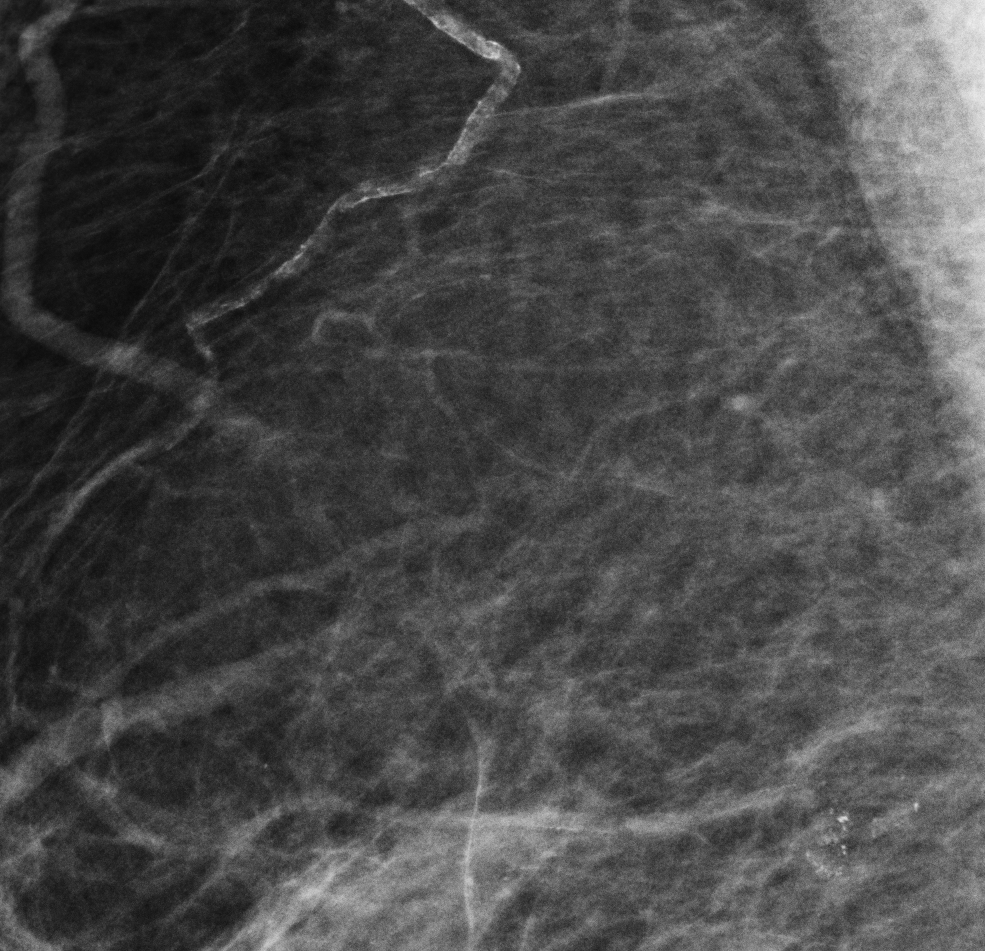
This image is cropped from a mammogram.
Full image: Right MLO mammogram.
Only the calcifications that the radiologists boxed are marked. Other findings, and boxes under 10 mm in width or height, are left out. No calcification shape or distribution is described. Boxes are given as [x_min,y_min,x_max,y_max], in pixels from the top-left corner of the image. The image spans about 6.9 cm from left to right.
In the image, one box marks calcifications, at [761,744,940,906].
The box measures about 13 x 11 mm (width x height).